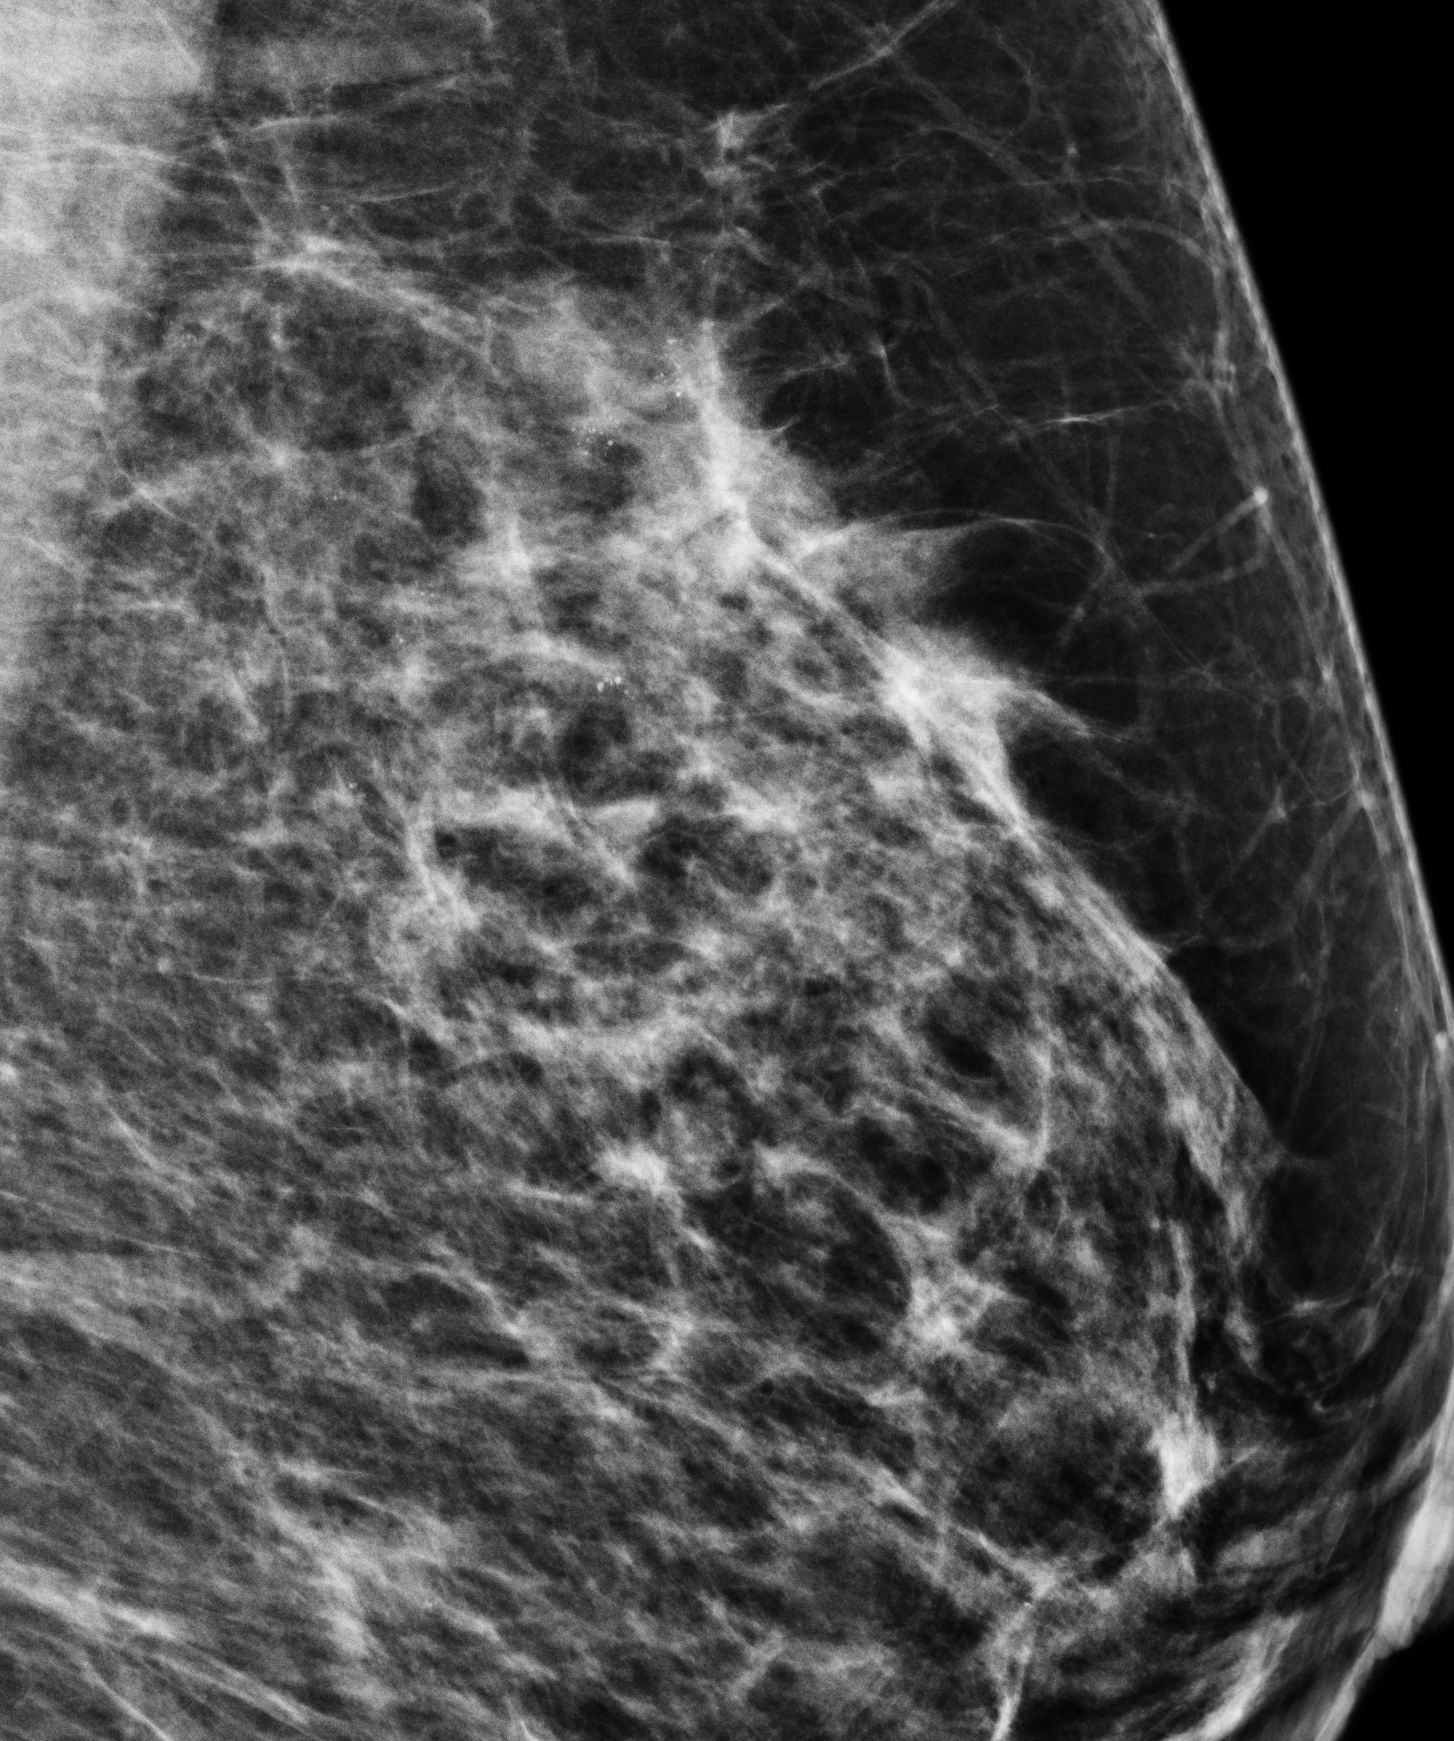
Part of a mammogram, cropped from the full view.
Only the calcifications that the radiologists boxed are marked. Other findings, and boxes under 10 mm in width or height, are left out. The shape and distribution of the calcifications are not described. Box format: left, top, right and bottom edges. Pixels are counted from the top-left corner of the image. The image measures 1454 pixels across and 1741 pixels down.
Marked: calcifications, at {"left": 560, "top": 229, "right": 824, "bottom": 750}.